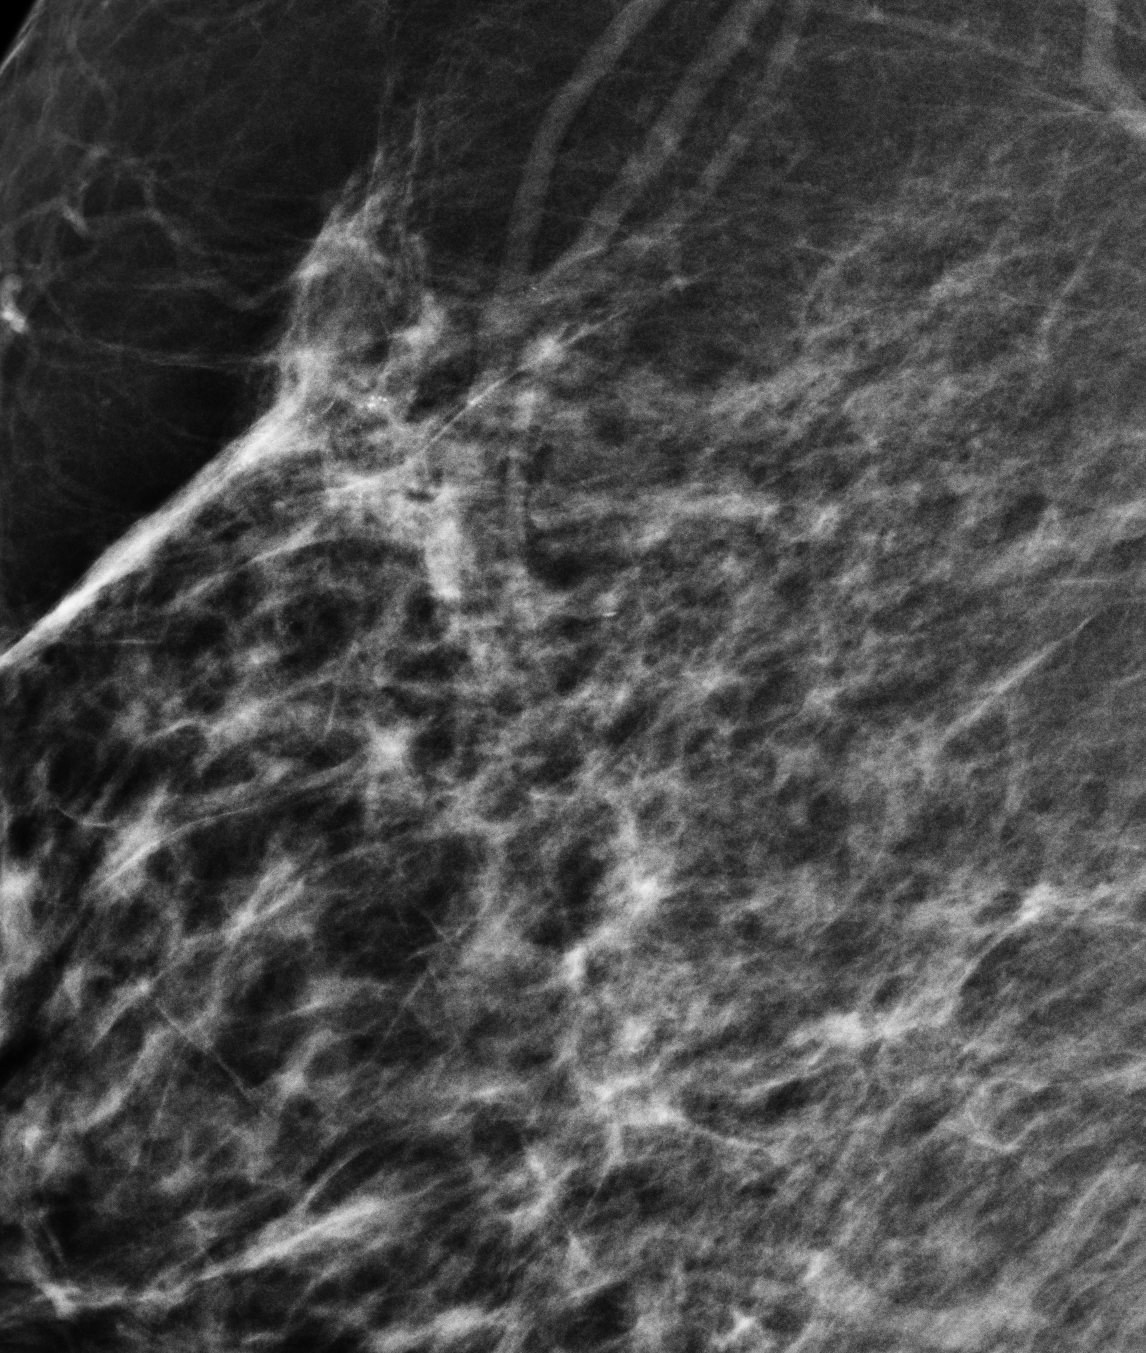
Cropped detail of a digital mammogram.
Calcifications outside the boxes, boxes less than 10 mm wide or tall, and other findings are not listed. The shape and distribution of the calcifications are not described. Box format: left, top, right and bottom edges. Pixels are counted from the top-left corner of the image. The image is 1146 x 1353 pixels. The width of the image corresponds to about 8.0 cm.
Marked microcalcifications: {"left": 205, "top": 230, "right": 600, "bottom": 546}
Box size (width x height): about 28 x 22 mm